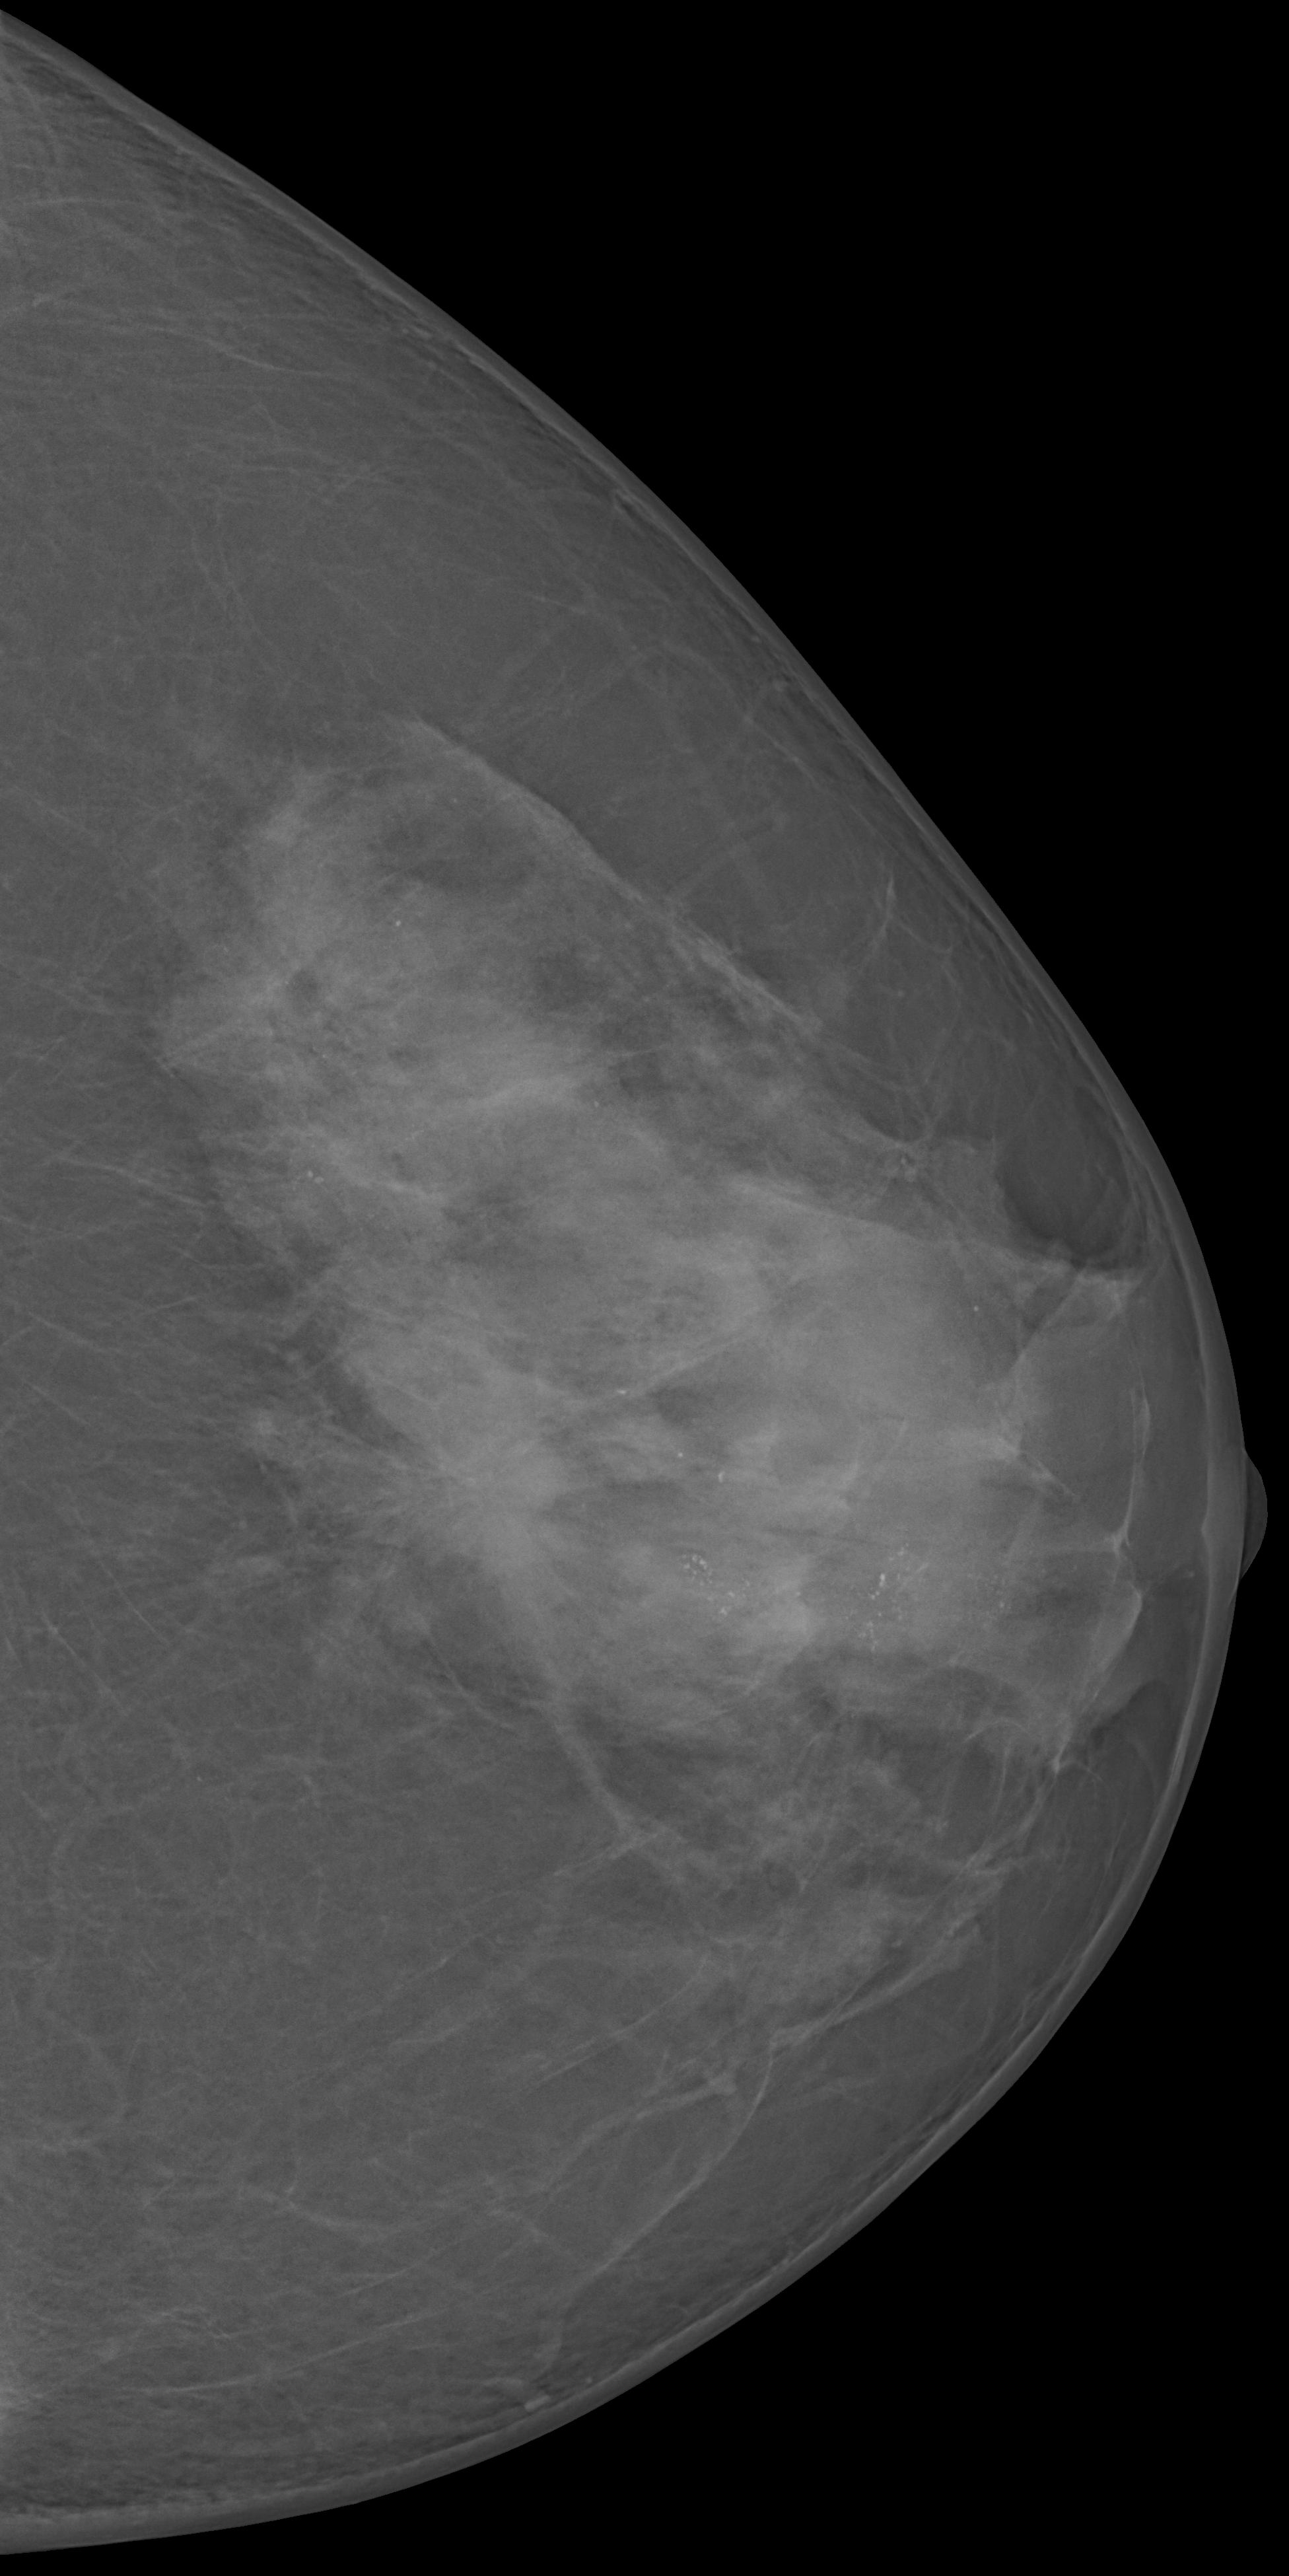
Mammogram of the left breast, craniocaudal (CC) view.
Mammography unit: Philips.
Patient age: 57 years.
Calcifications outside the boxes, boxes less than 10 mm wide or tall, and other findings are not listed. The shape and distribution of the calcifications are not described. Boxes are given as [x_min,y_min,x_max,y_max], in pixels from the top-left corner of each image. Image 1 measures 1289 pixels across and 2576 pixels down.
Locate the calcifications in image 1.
Marked in image 1: microcalcifications, at [650,1500,1103,1644].
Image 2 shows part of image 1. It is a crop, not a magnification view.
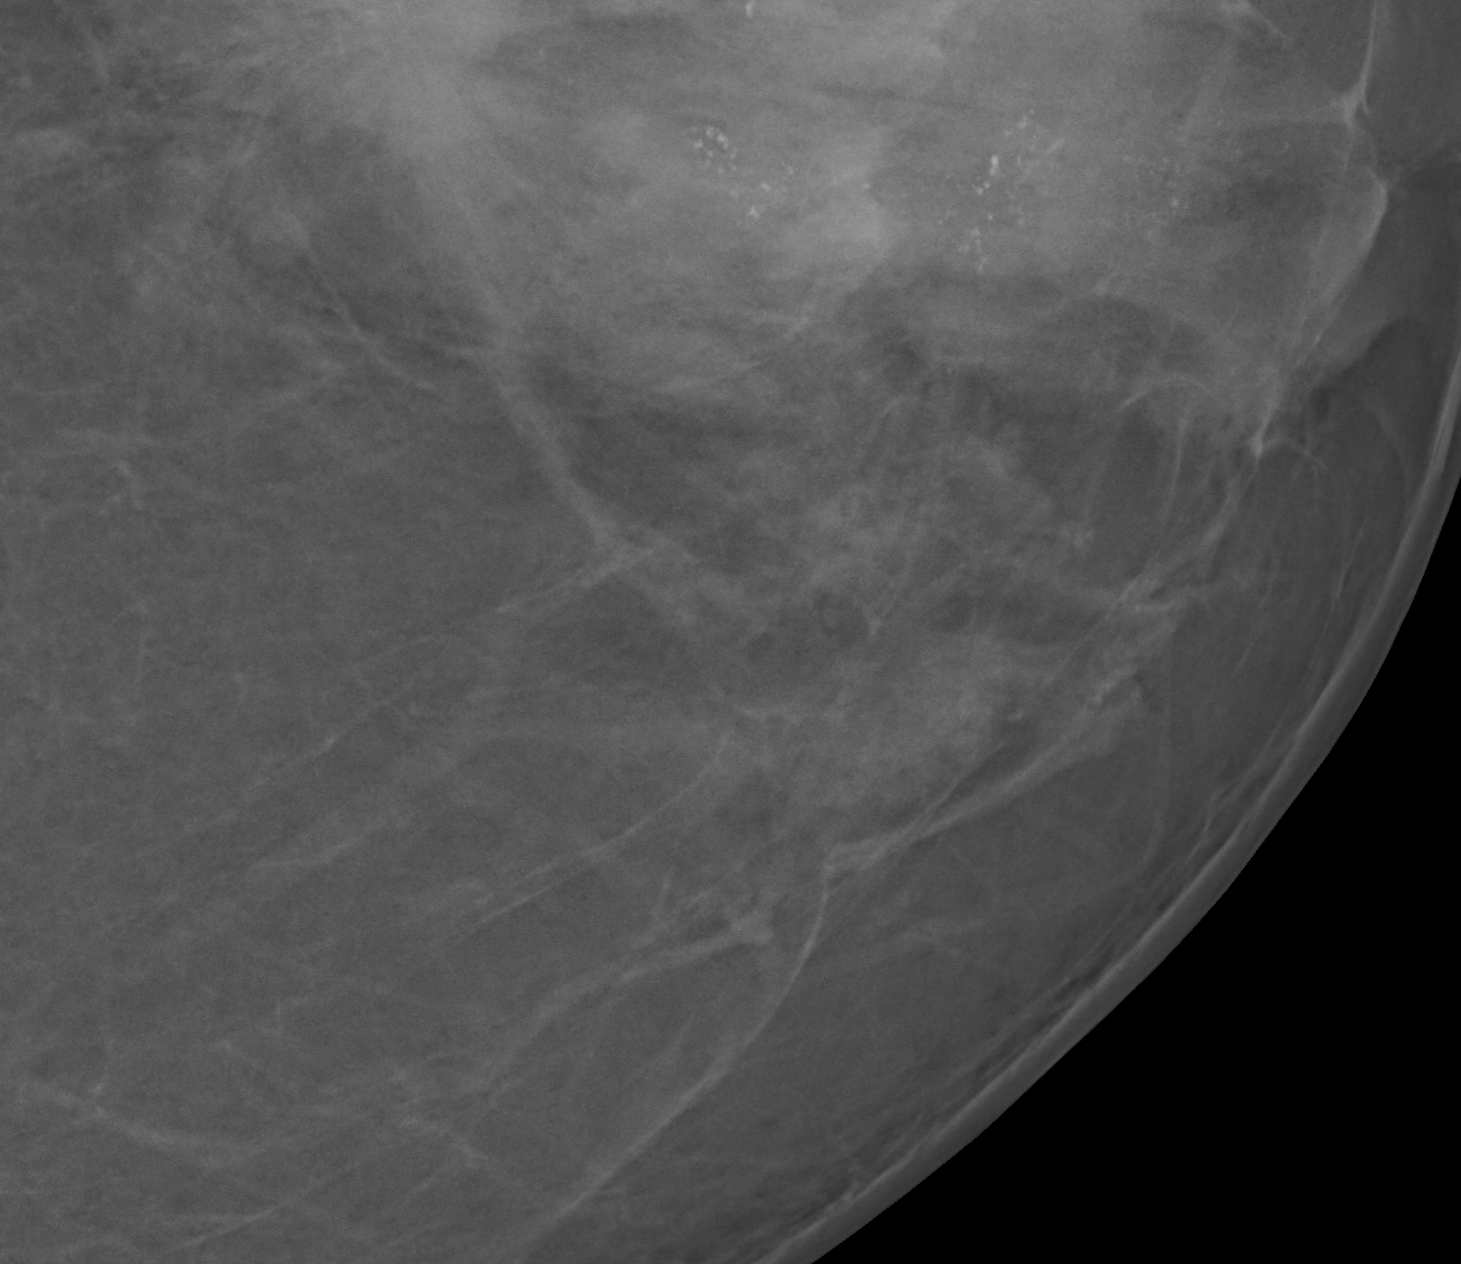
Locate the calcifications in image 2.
Within this crop (image 2) the box around the marked calcifications lies at [642,44,1328,262].